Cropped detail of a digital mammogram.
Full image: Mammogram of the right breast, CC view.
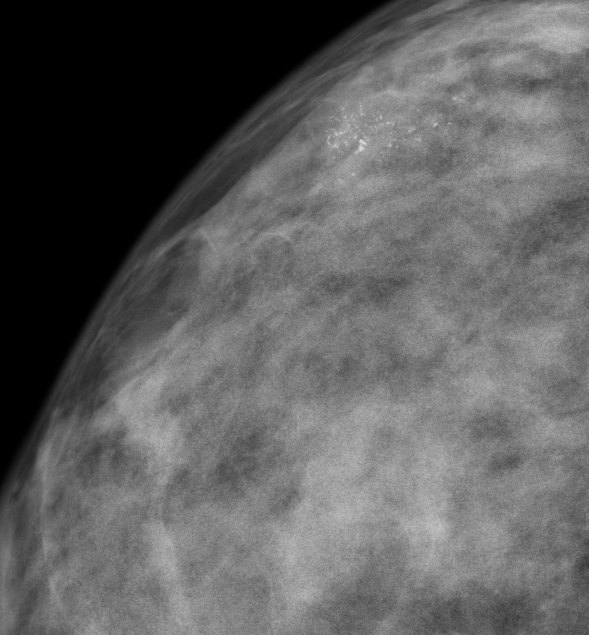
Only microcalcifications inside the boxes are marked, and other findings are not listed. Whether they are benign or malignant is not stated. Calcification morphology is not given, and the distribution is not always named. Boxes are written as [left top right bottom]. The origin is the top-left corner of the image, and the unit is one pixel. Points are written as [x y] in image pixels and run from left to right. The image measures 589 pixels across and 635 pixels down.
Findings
The radiologists marked microcalcifications: [312 70 470 186].
21 individual microcalcifications are marked: [328 137], [333 157], [335 145], [340 133], [343 108], [345 117], [353 119], [353 174], [356 126], [361 141], [361 148], [362 114], [380 116], [388 122], [389 145], [397 146], [410 130], [418 110], [435 124], [449 123], [454 98].